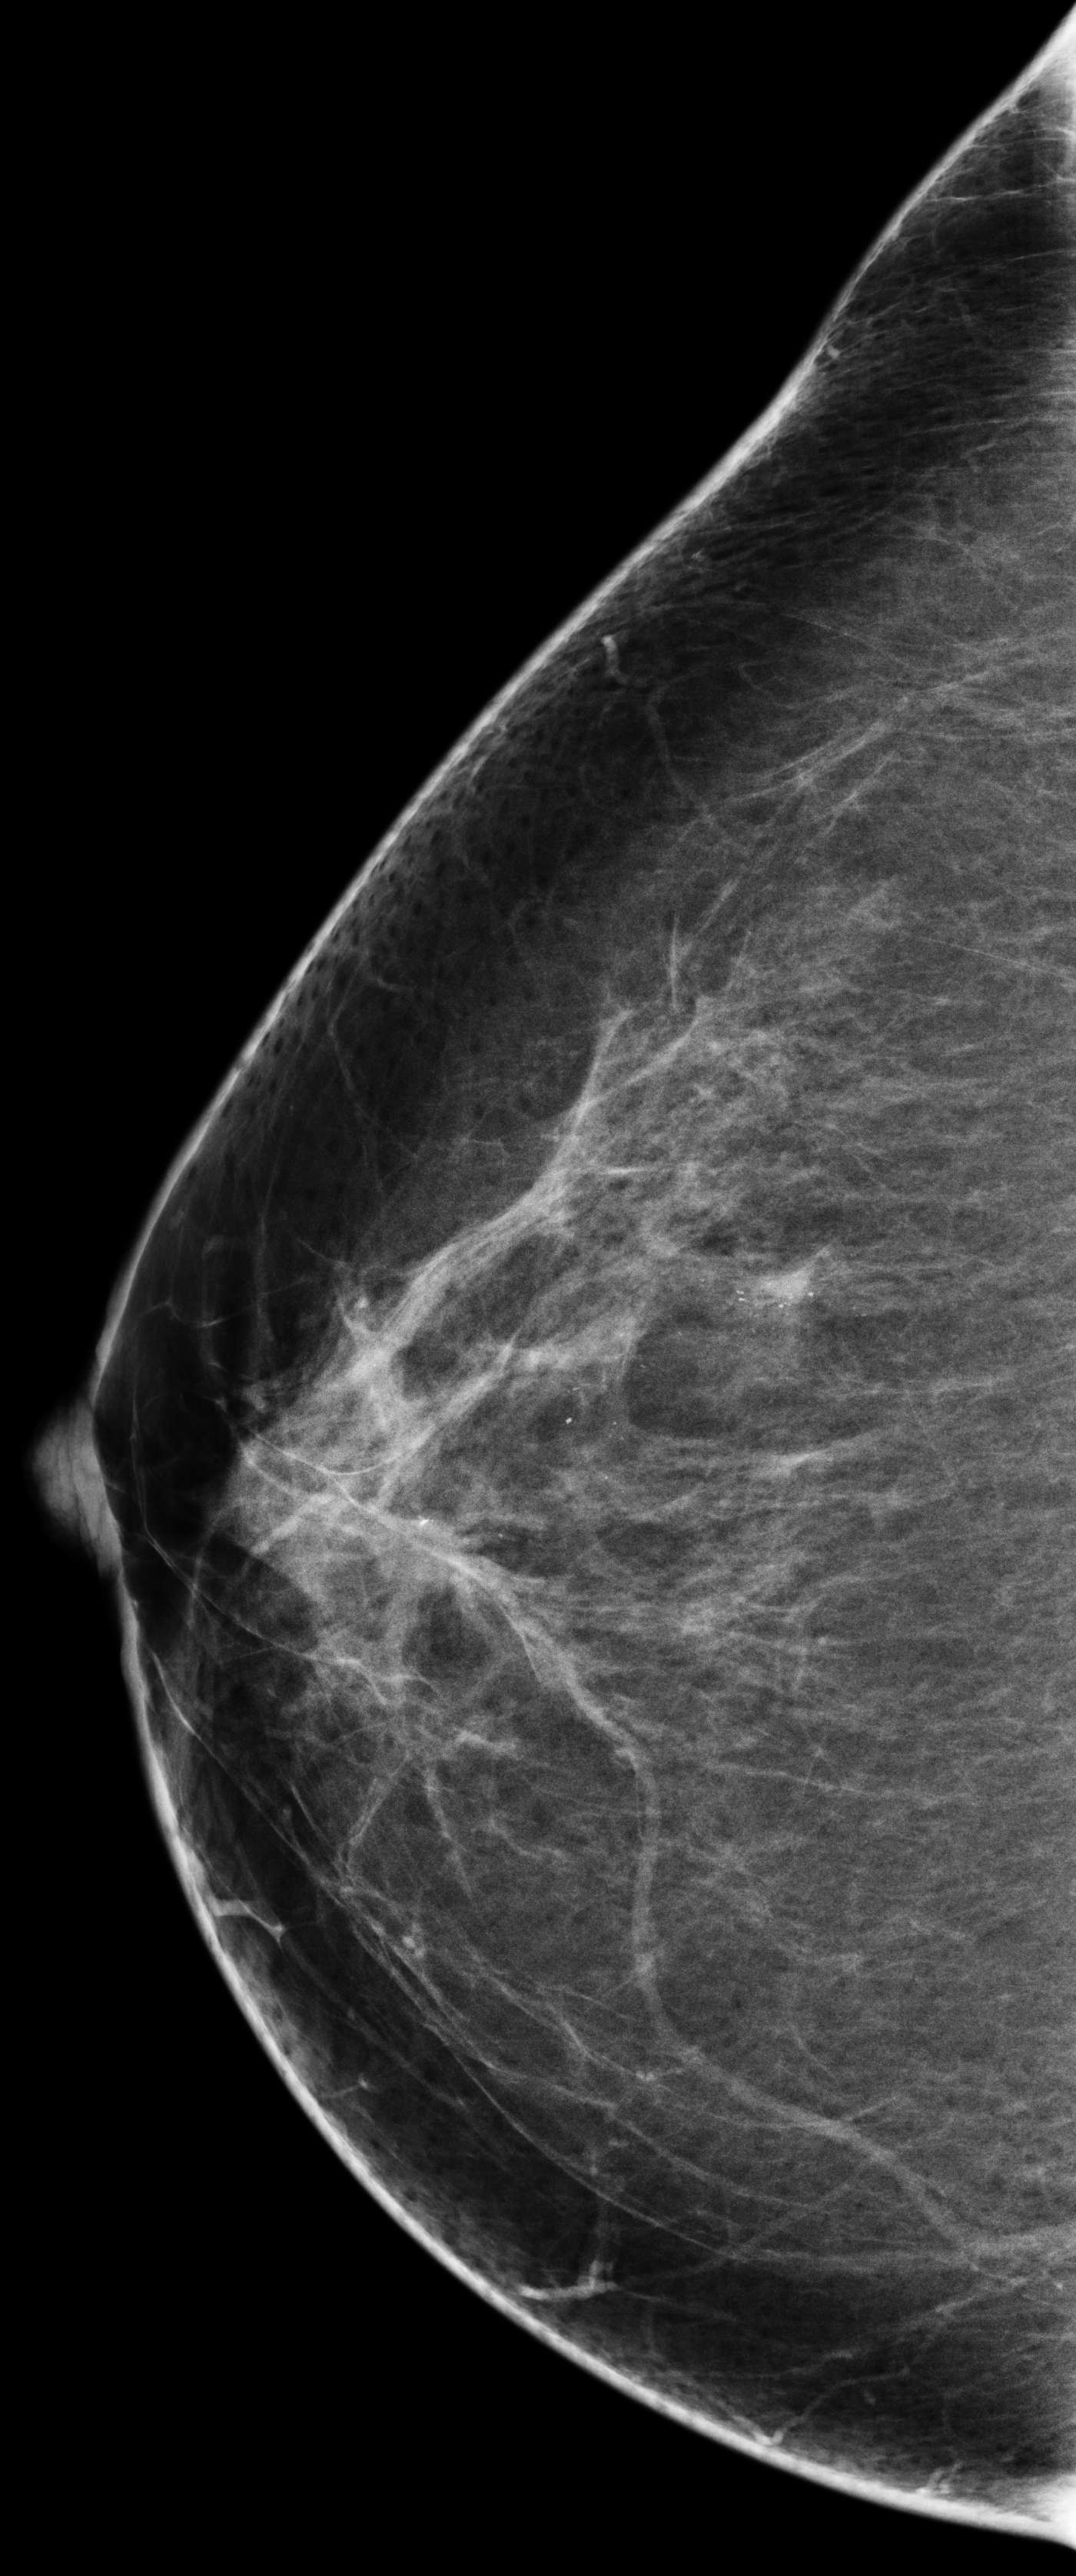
Craniocaudal (CC) view, right breast, digital mammogram.
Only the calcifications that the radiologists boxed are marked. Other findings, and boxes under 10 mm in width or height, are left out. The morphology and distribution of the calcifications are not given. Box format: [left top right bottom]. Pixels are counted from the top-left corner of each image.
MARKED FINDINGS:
Microcalcifications are marked in image 1 (one box): [683 1261 889 1373].
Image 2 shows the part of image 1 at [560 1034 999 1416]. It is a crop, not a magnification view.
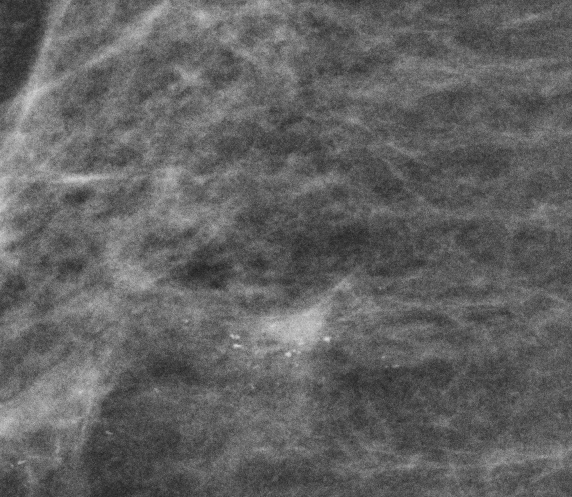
The marked calcifications lie within [161 296 429 441] in image 2.